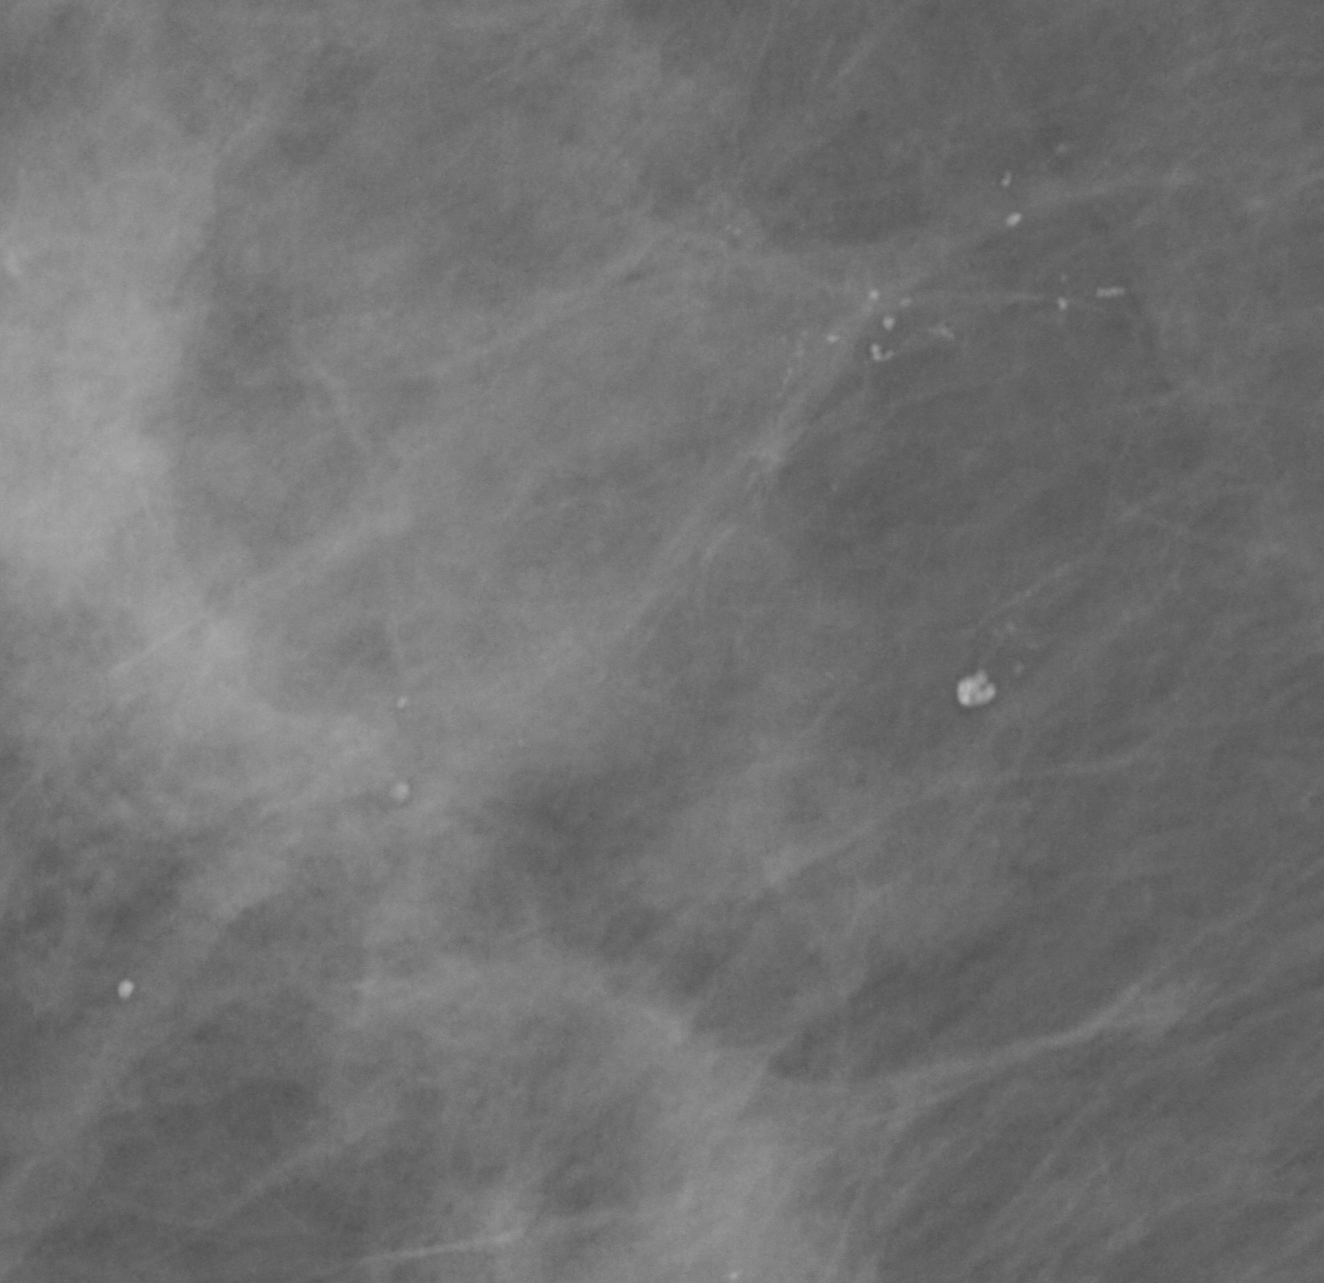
Part of a mammogram, cropped from the full view.
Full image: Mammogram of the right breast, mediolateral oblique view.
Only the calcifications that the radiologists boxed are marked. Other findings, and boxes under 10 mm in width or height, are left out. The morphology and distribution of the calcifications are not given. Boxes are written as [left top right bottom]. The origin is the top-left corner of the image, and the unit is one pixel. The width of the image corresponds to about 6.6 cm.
Marked: calcifications, at [681 165 1130 436].
The box measures about 22 x 14 mm (width x height).